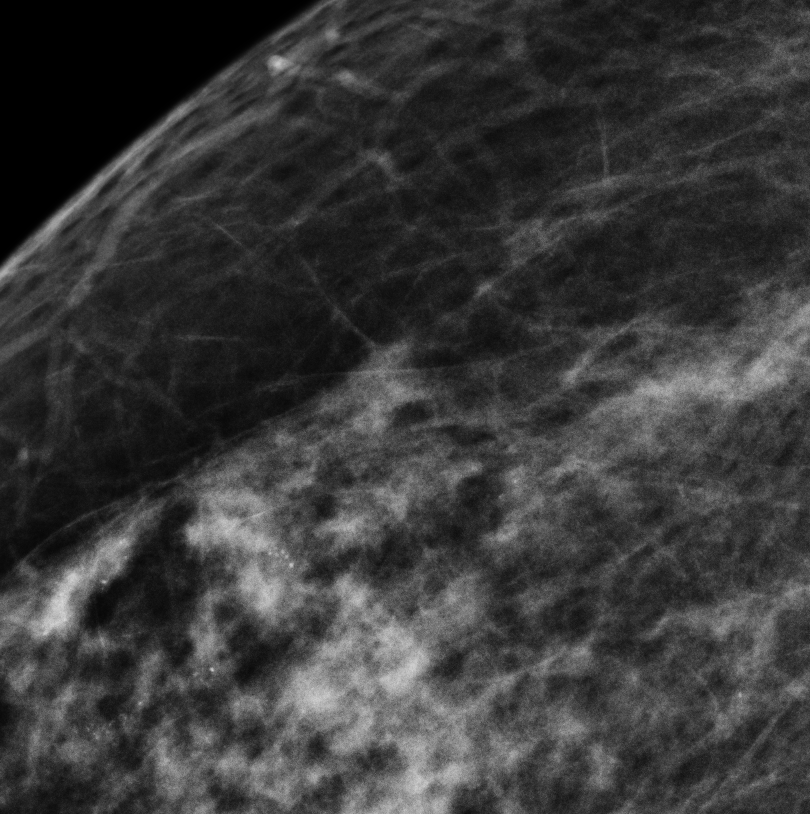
This image is cropped from a mammogram.
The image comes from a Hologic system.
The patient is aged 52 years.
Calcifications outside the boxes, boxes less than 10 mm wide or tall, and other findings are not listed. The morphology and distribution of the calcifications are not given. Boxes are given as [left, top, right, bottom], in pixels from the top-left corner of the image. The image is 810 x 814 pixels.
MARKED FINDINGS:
In the image, one box marks calcifications, at [176, 463, 353, 634].